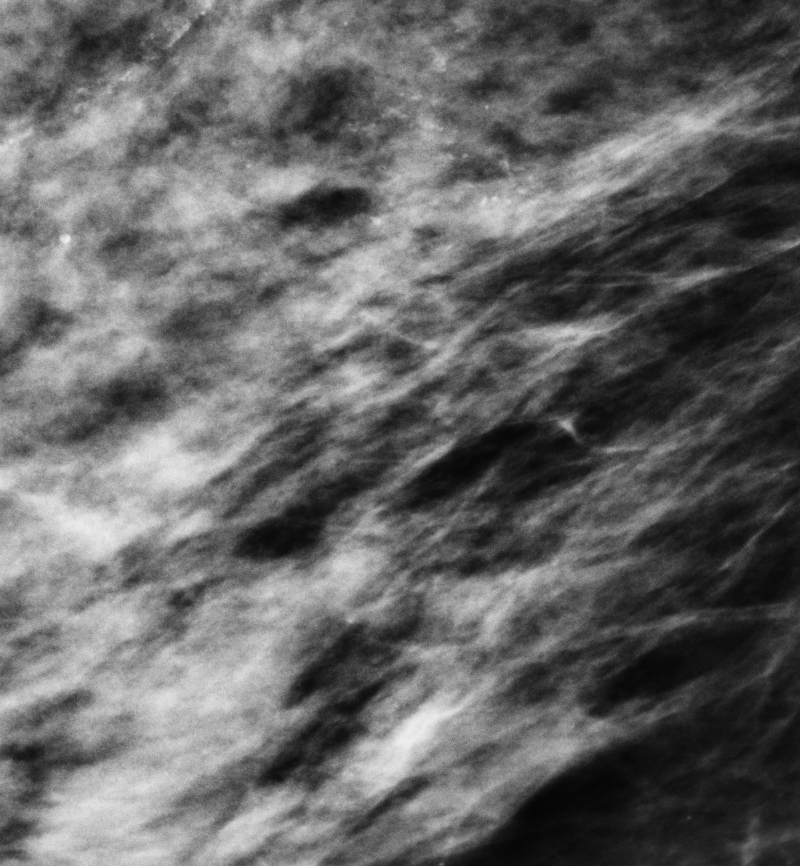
Part of a mammogram, cropped from the full view.
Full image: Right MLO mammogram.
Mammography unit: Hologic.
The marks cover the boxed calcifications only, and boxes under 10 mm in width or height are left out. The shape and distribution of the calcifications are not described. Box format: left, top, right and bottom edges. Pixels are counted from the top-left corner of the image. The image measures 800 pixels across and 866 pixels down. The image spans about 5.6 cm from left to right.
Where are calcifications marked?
Marked: microcalcifications, at {"left": 389, "top": 84, "right": 644, "bottom": 256}.
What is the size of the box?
Size of the box: about 18 x 12 mm (width x height).